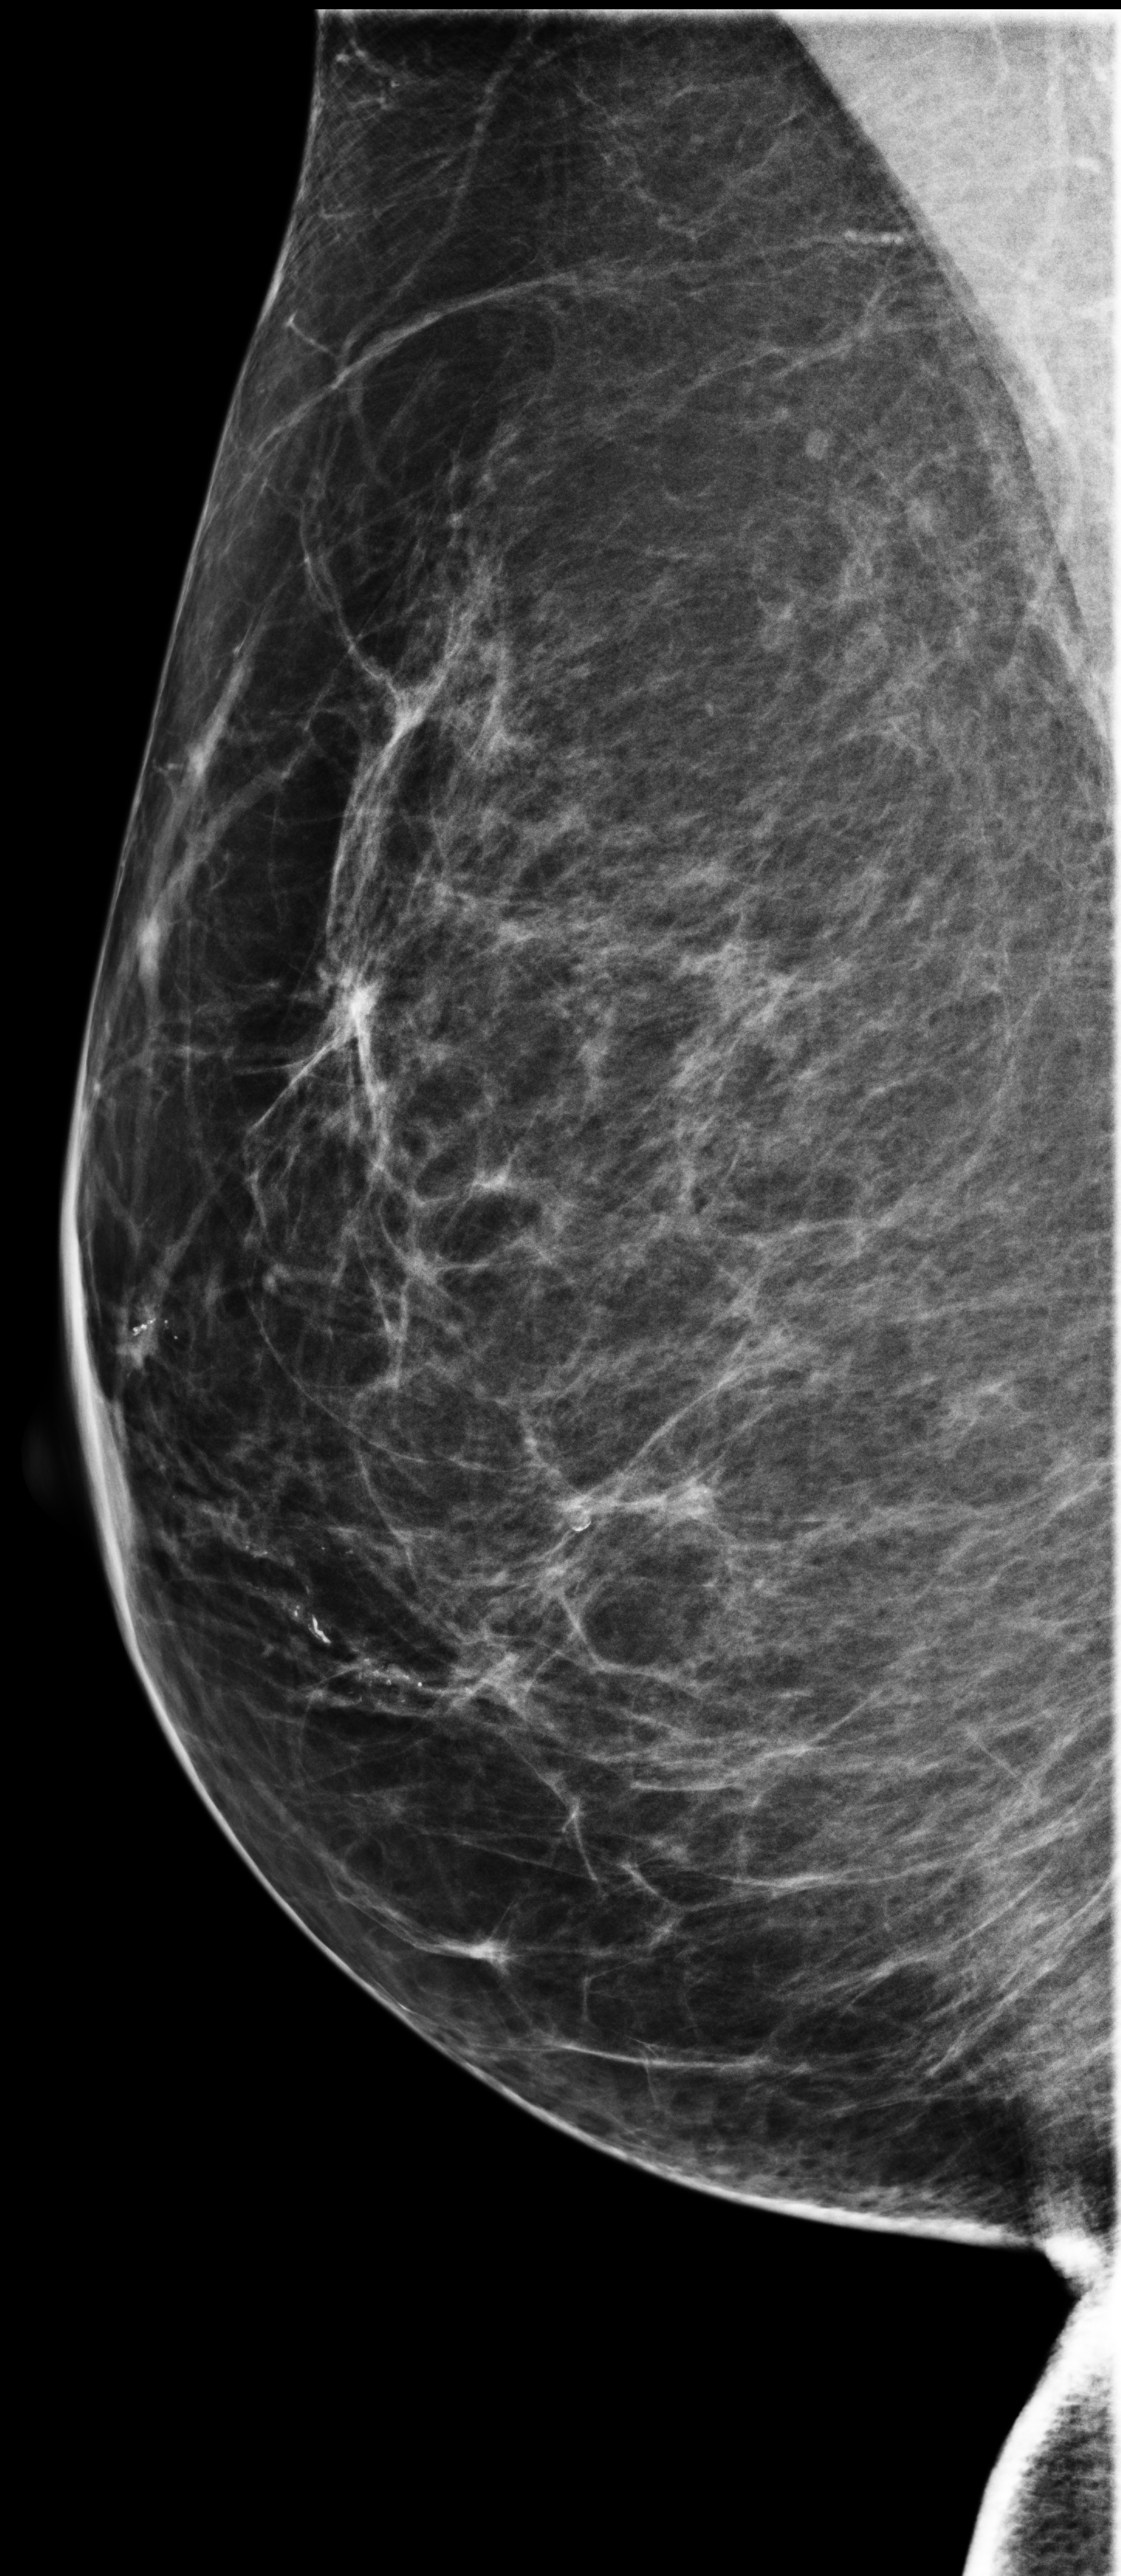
Digital mammography, right breast, mediolateral oblique projection.
The image comes from a Hologic system.
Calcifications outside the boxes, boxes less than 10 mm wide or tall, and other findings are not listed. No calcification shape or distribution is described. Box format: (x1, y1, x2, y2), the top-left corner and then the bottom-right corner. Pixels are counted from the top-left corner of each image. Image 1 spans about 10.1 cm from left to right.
In image 1, one box marks microcalcifications, at (152, 1461, 459, 1718).
The box measures about 28 x 23 mm (width x height).
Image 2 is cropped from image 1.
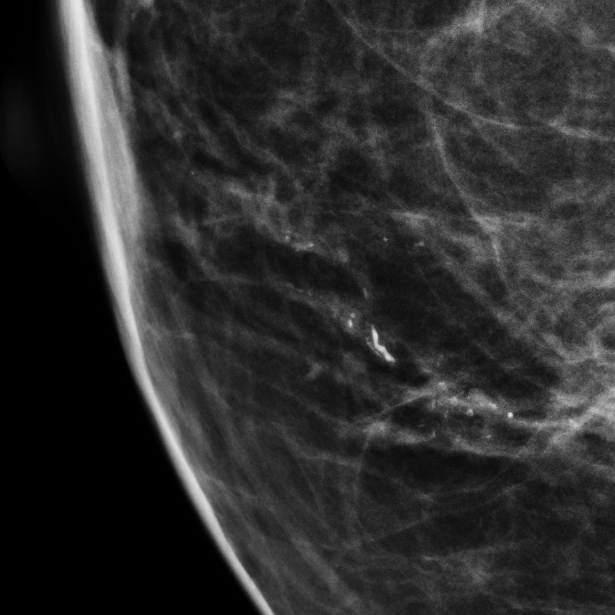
Microcalcifications are marked in image 2 (one box): (164, 127, 561, 459).